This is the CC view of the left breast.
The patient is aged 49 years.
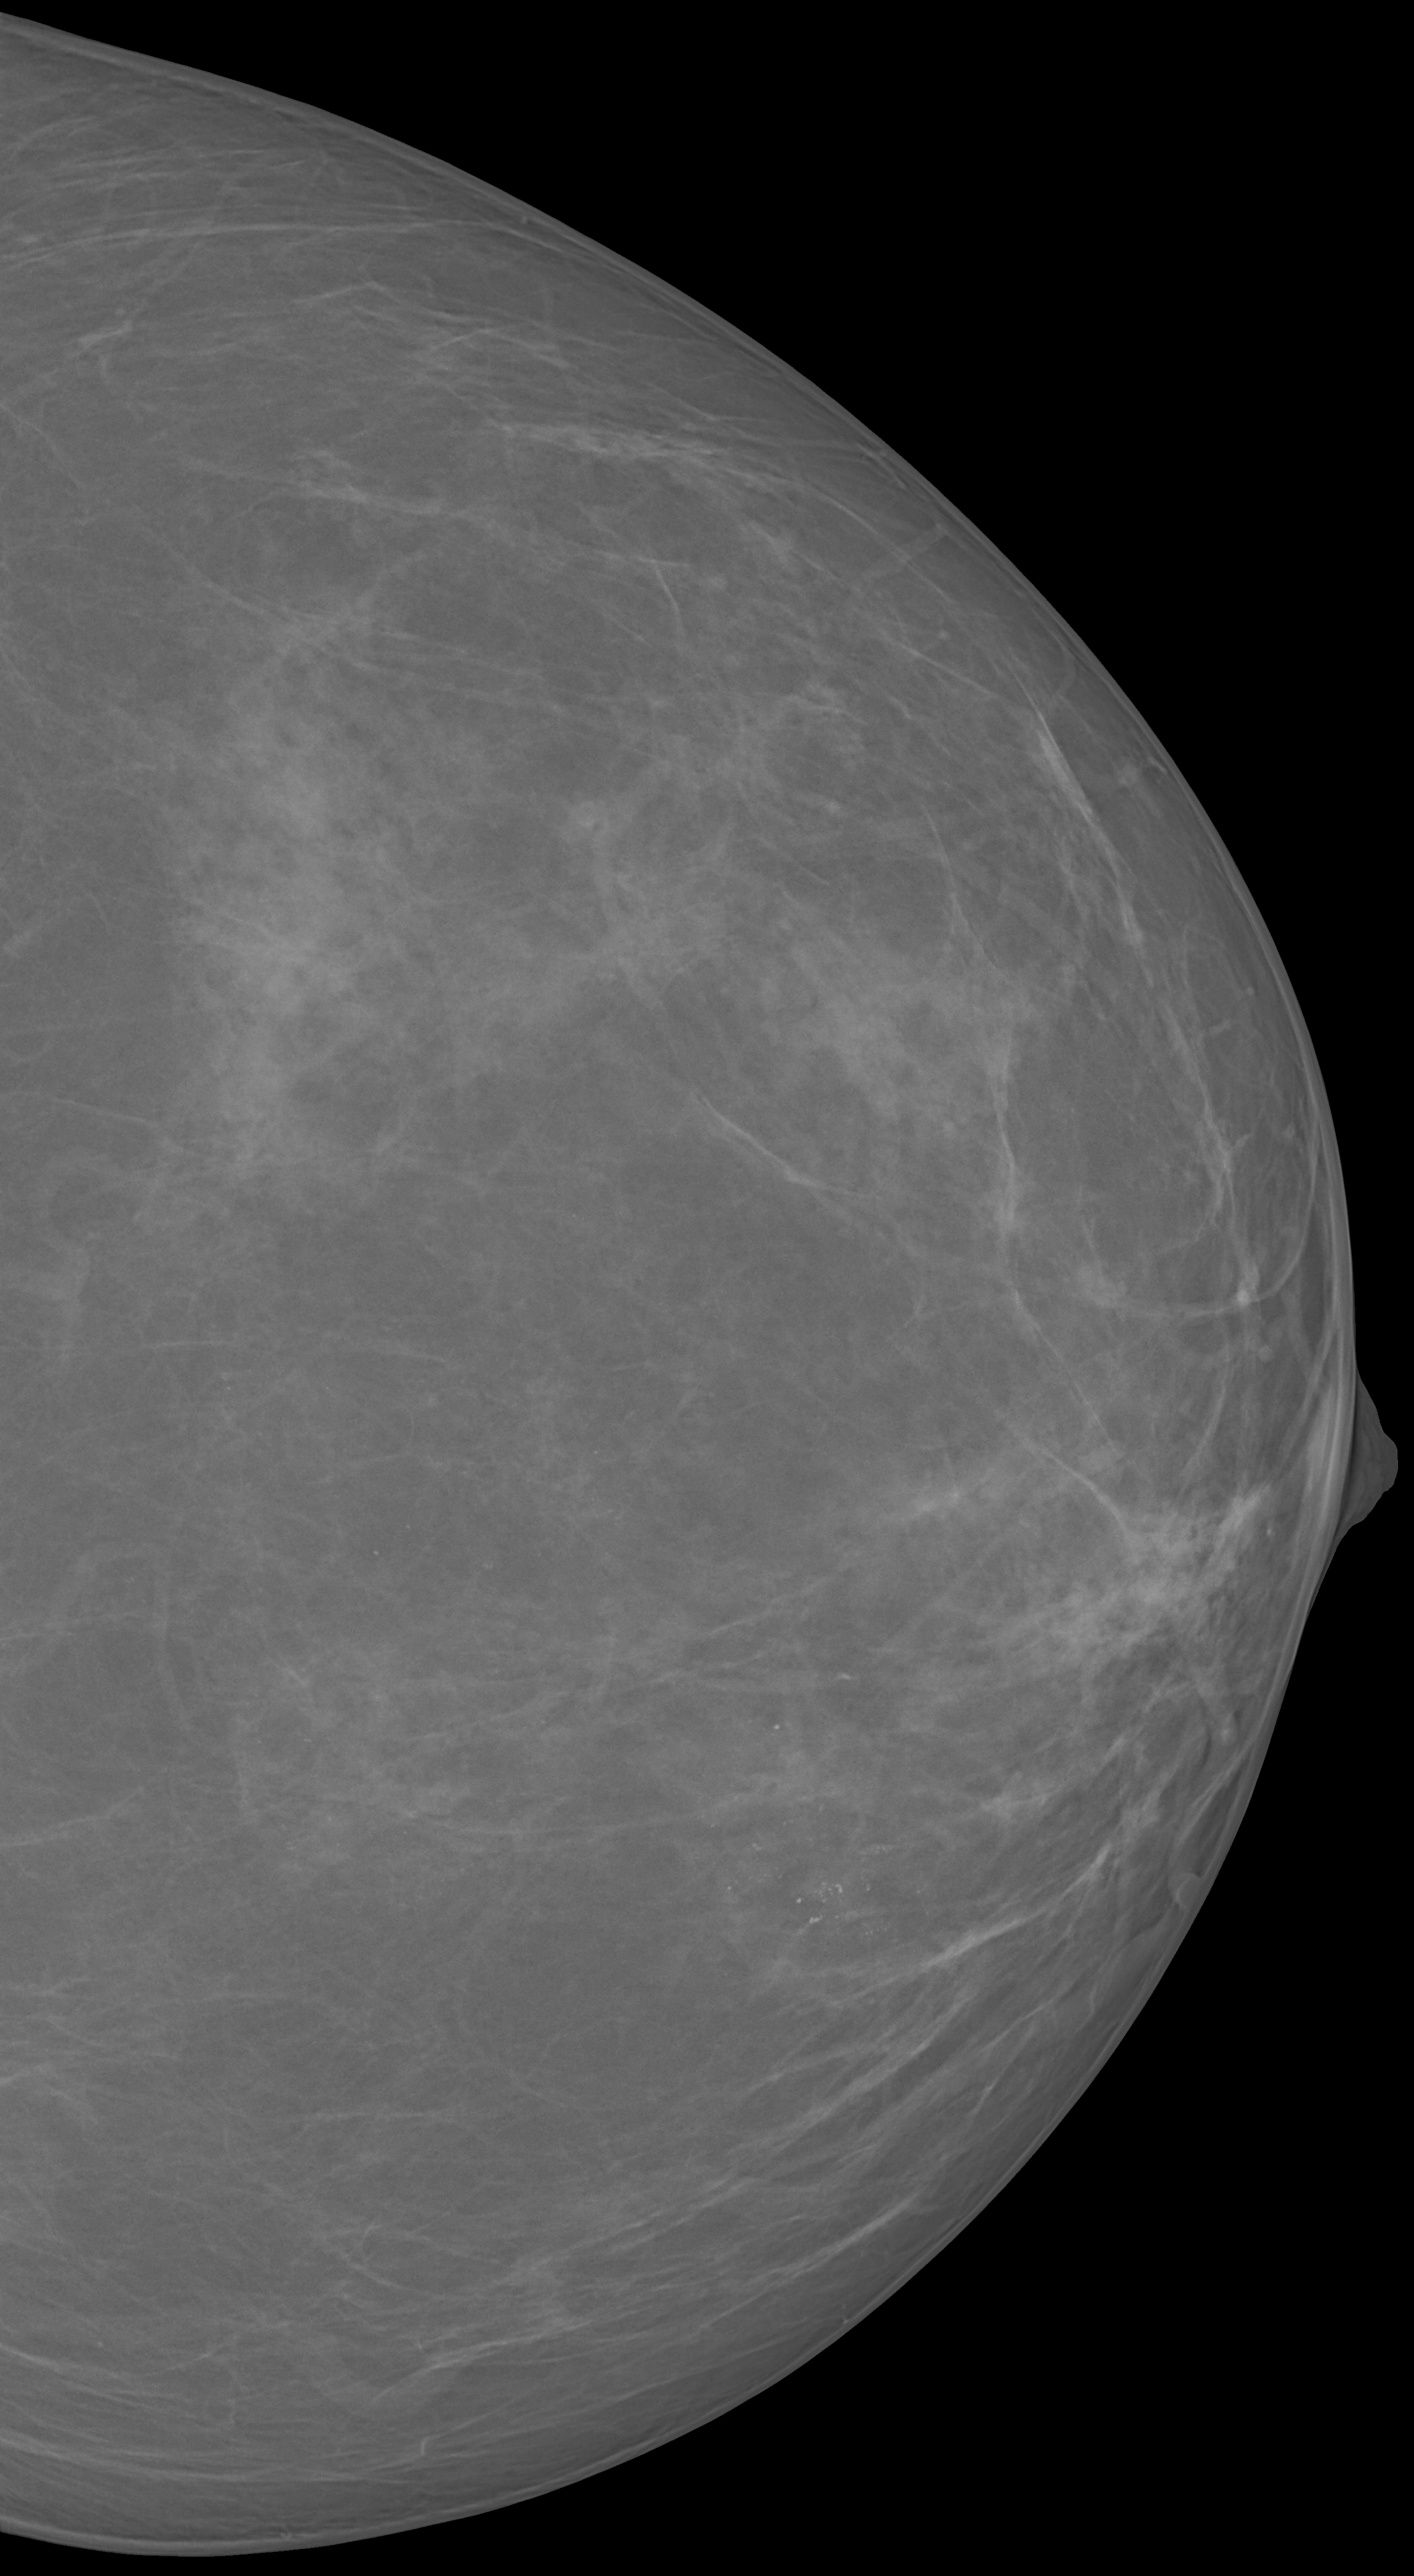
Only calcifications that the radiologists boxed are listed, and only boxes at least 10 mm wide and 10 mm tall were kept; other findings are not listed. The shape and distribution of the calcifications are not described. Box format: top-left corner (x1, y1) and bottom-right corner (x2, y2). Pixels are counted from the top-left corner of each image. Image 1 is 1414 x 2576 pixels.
{"image": 1, "finding": "microcalcifications", "boxes": [{"x1": 241, "y1": 1535, "x2": 951, "y2": 2018}]}
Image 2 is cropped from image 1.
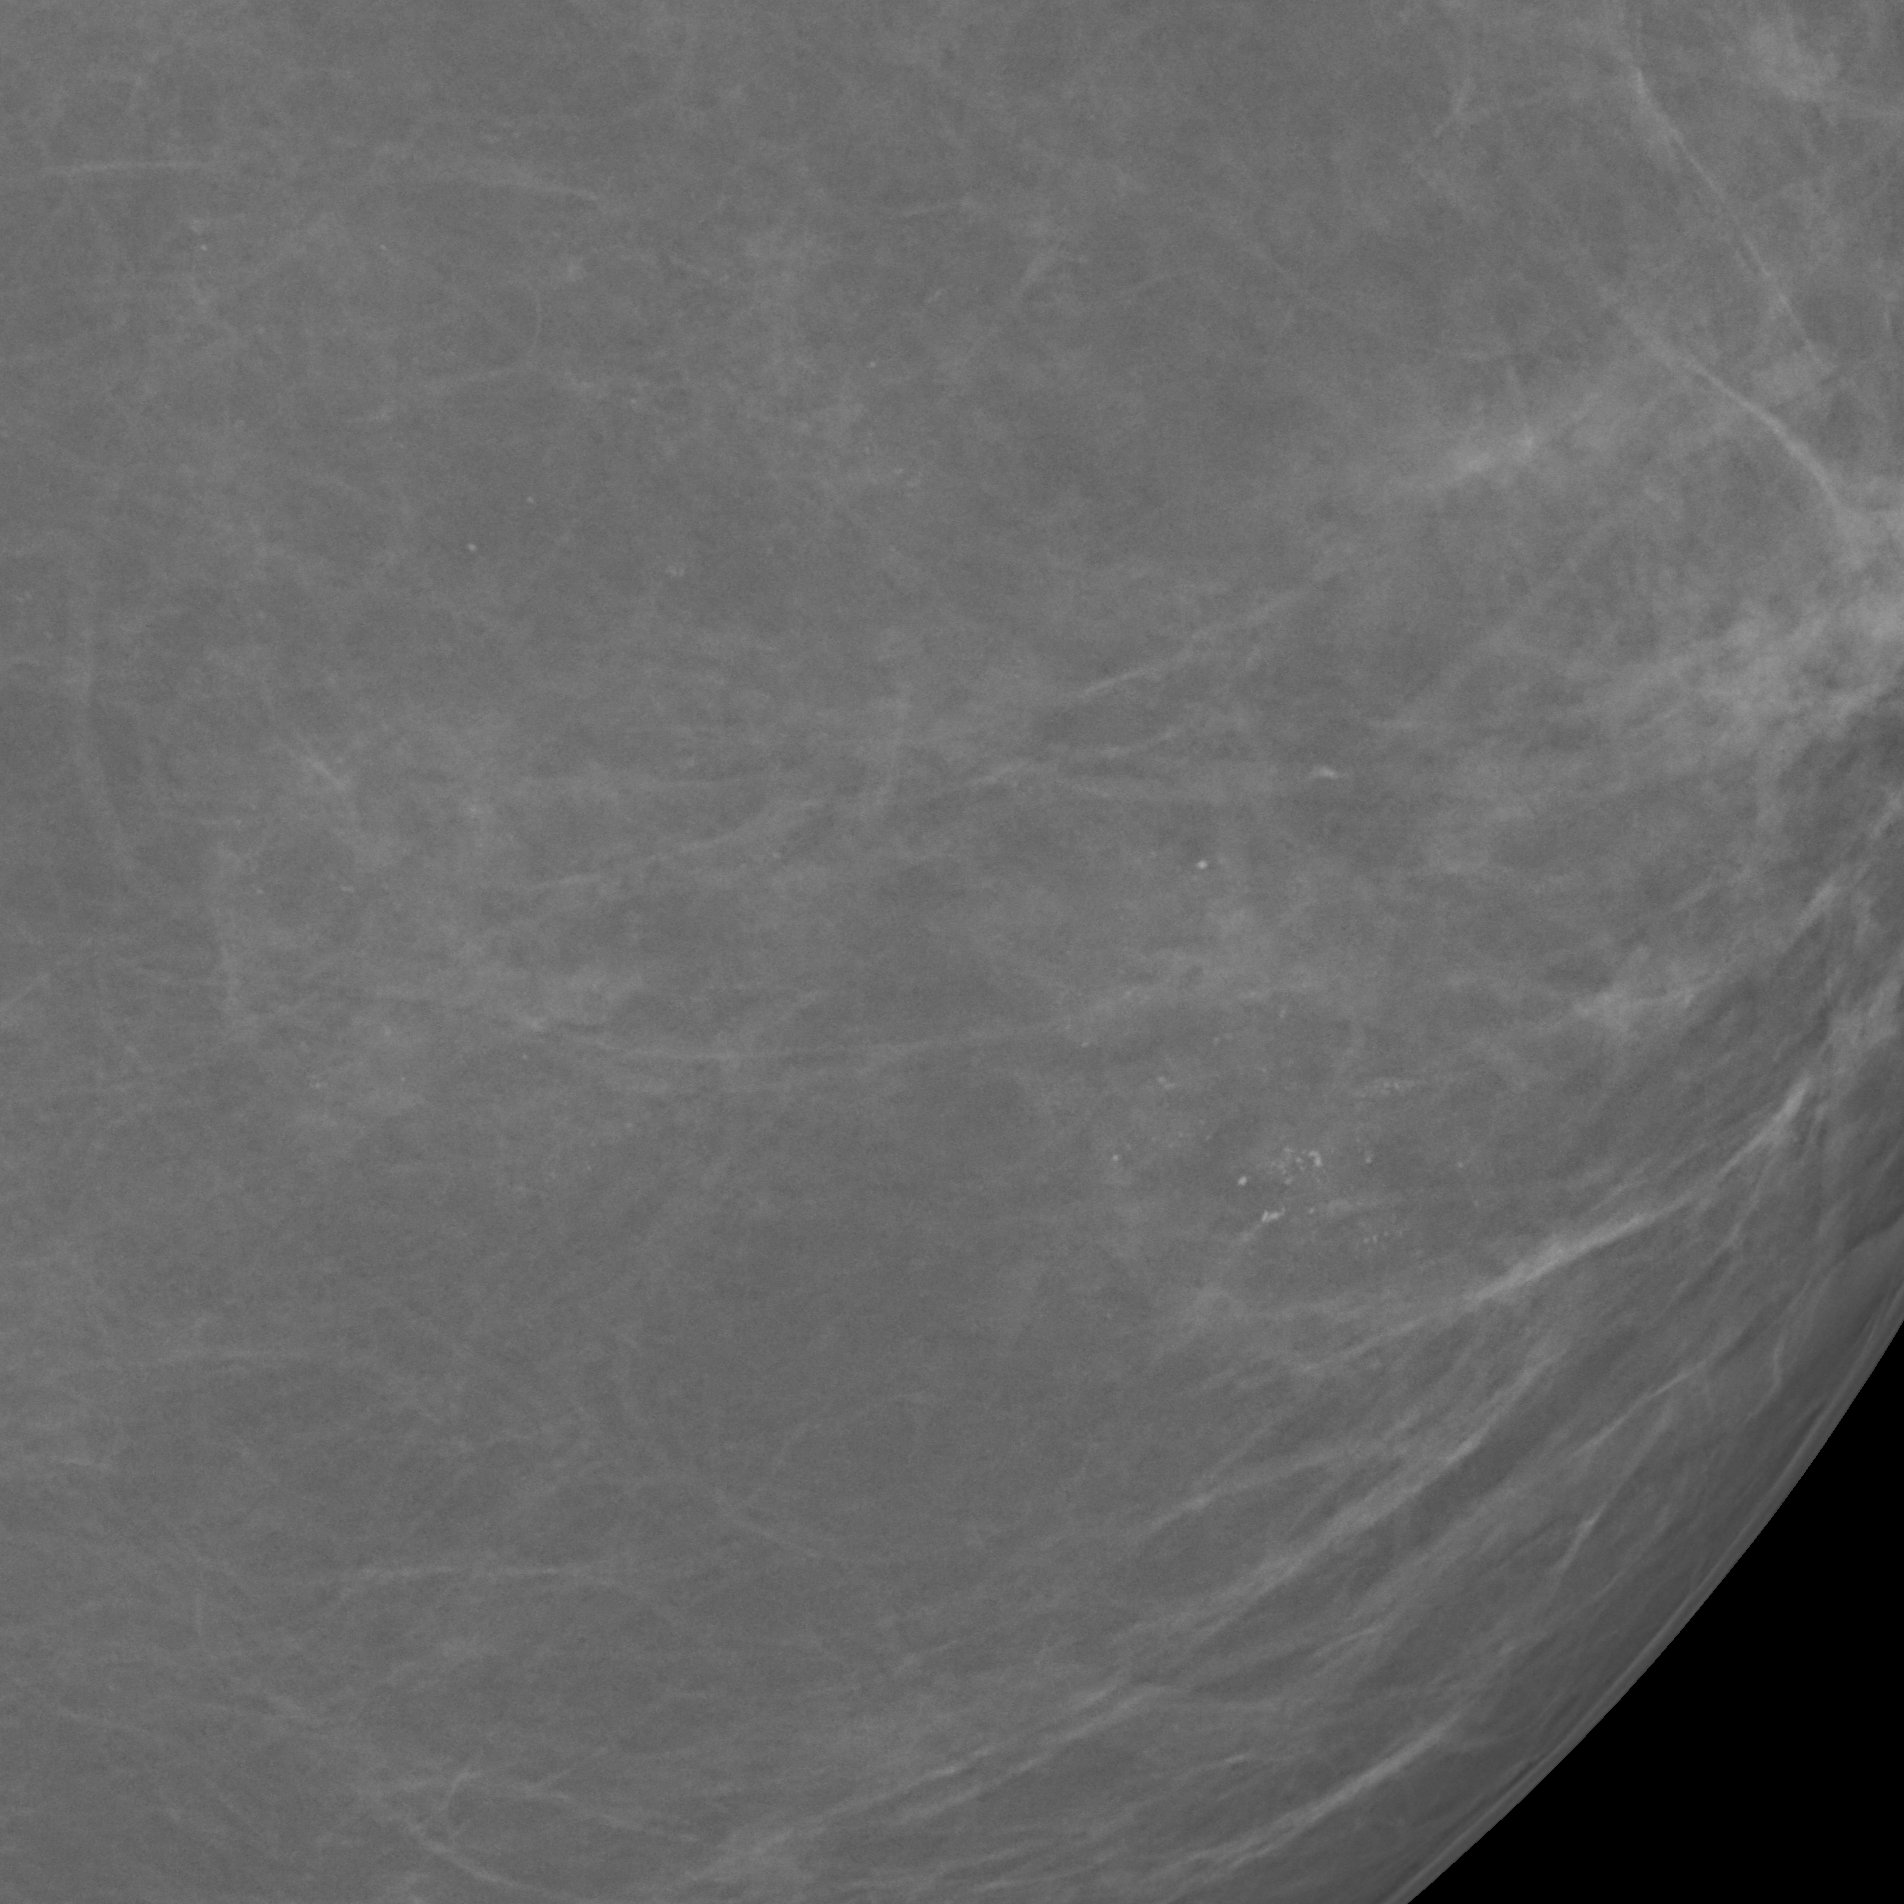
{"image": 2, "finding": "microcalcifications", "boxes": [{"x1": 226, "y1": 515, "x2": 1520, "y2": 1394}]}